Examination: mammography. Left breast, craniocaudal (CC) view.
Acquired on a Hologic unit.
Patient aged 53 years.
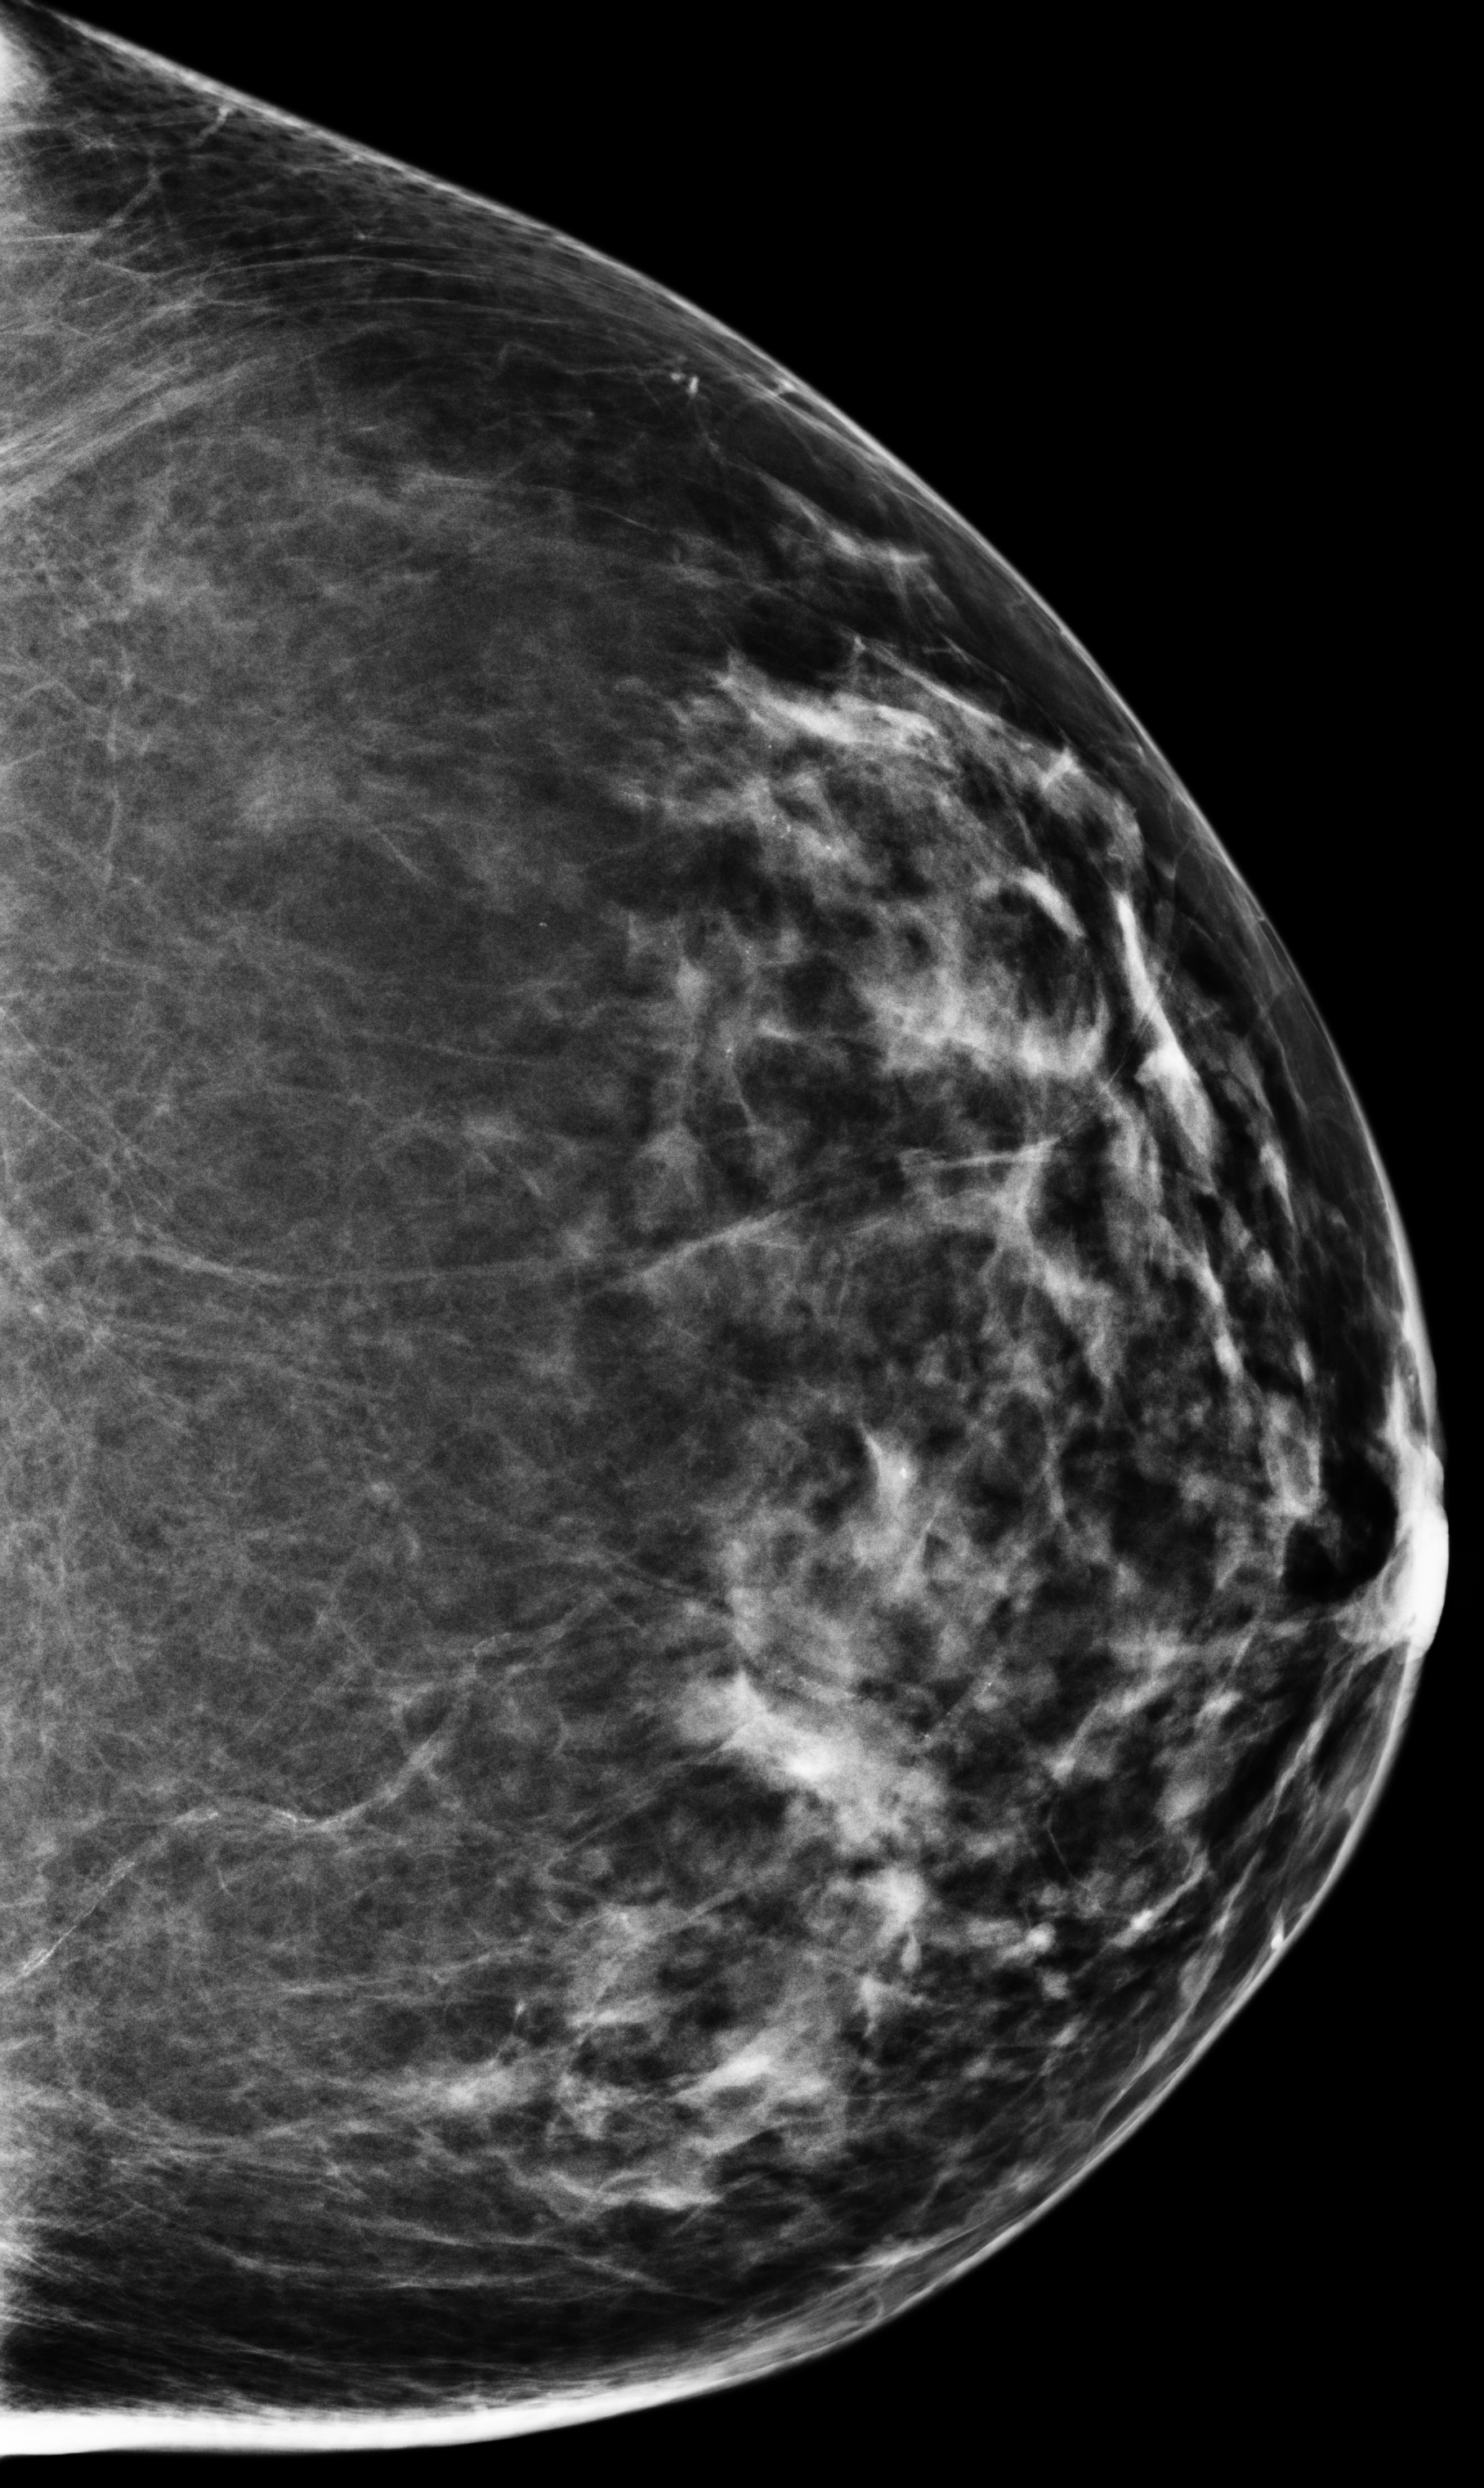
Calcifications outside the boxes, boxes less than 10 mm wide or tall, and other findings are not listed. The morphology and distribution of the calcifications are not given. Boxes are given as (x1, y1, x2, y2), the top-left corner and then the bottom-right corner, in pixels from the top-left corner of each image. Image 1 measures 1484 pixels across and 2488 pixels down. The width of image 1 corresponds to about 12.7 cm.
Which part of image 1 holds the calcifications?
Marked in image 1: calcifications, at (674, 715, 911, 881).
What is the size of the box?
Size of the box: about 20 x 14 mm (width x height).
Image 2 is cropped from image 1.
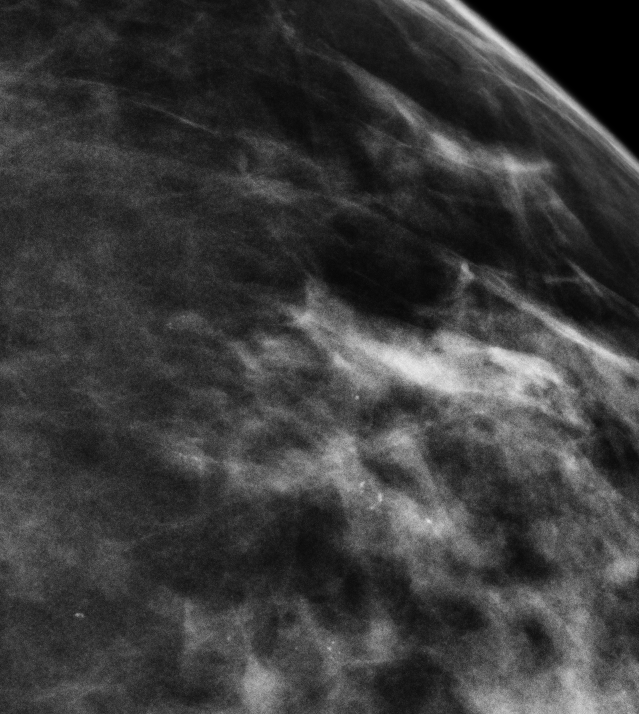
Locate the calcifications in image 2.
The marked calcifications lie within (240, 359, 530, 562) in image 2.